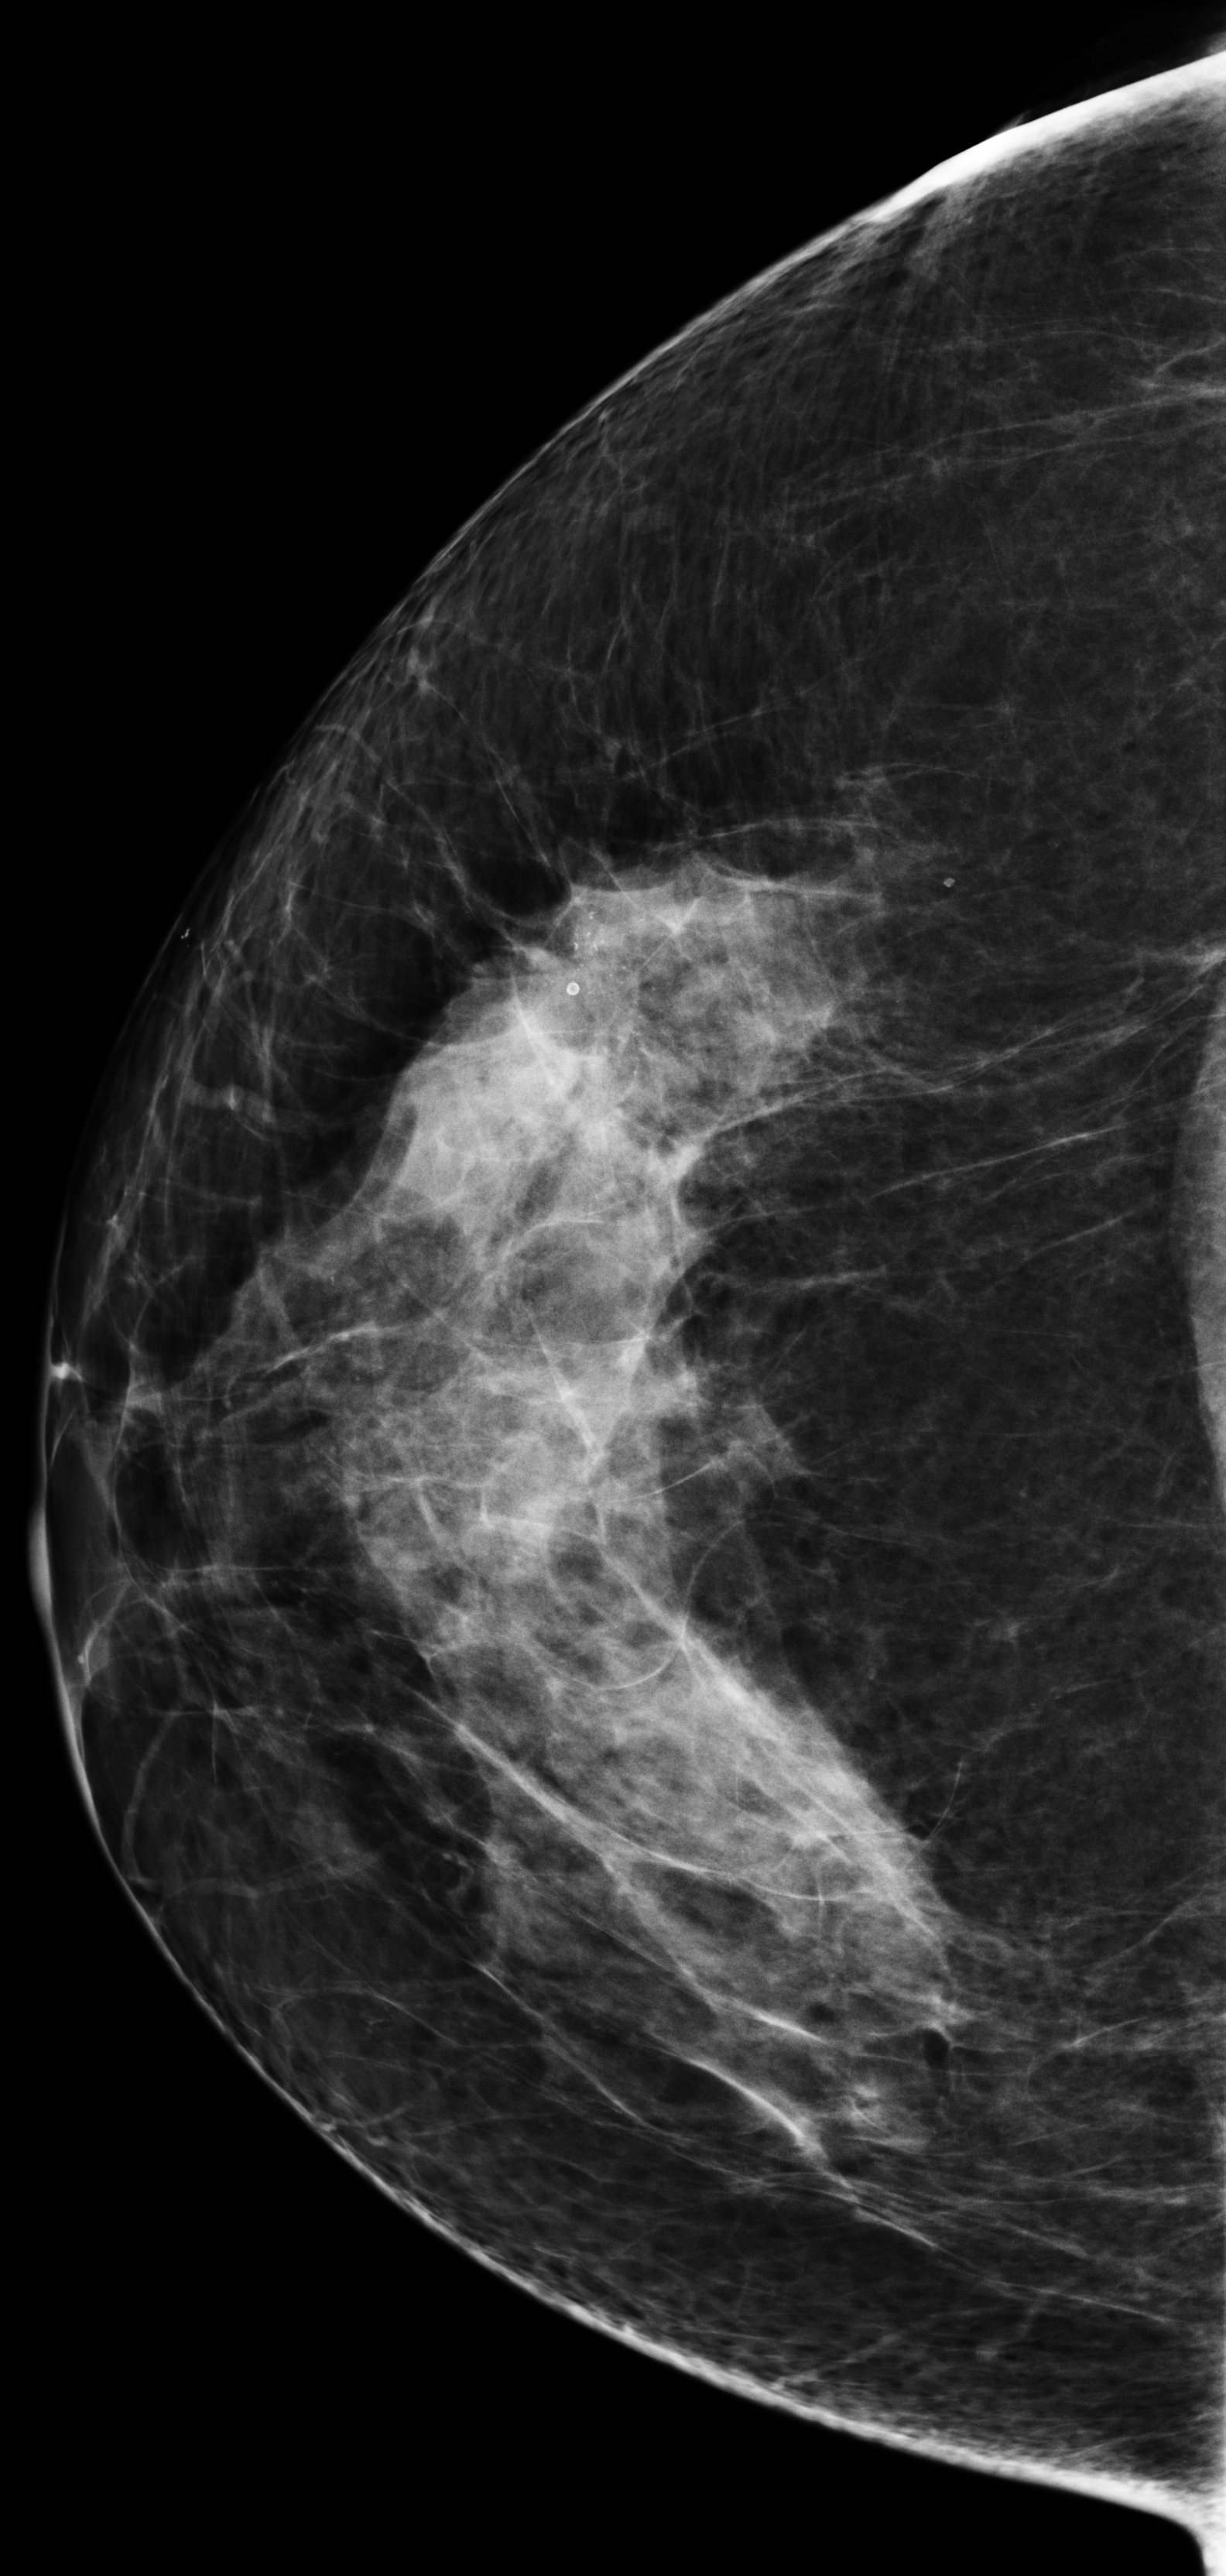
This is the craniocaudal (CC) view of the right breast.
The image comes from a Hologic system.
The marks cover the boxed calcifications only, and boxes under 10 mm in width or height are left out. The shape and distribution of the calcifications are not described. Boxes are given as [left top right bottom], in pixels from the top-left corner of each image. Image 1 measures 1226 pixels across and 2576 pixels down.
Marked calcifications in image 1: [529 882 650 1105]
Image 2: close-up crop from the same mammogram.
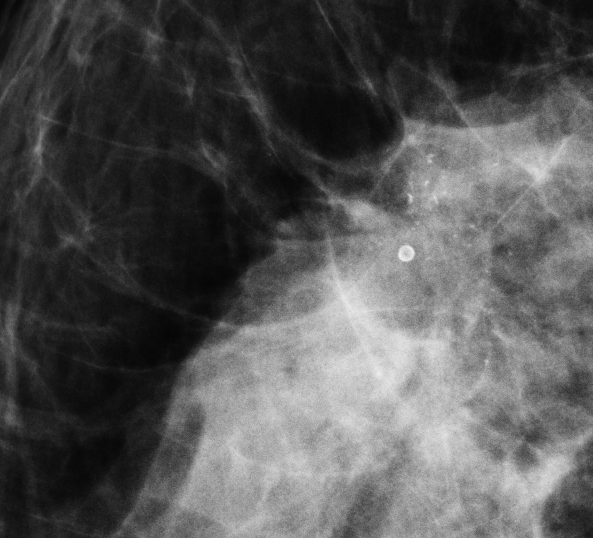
Marked calcifications in image 2: [350 115 506 403]